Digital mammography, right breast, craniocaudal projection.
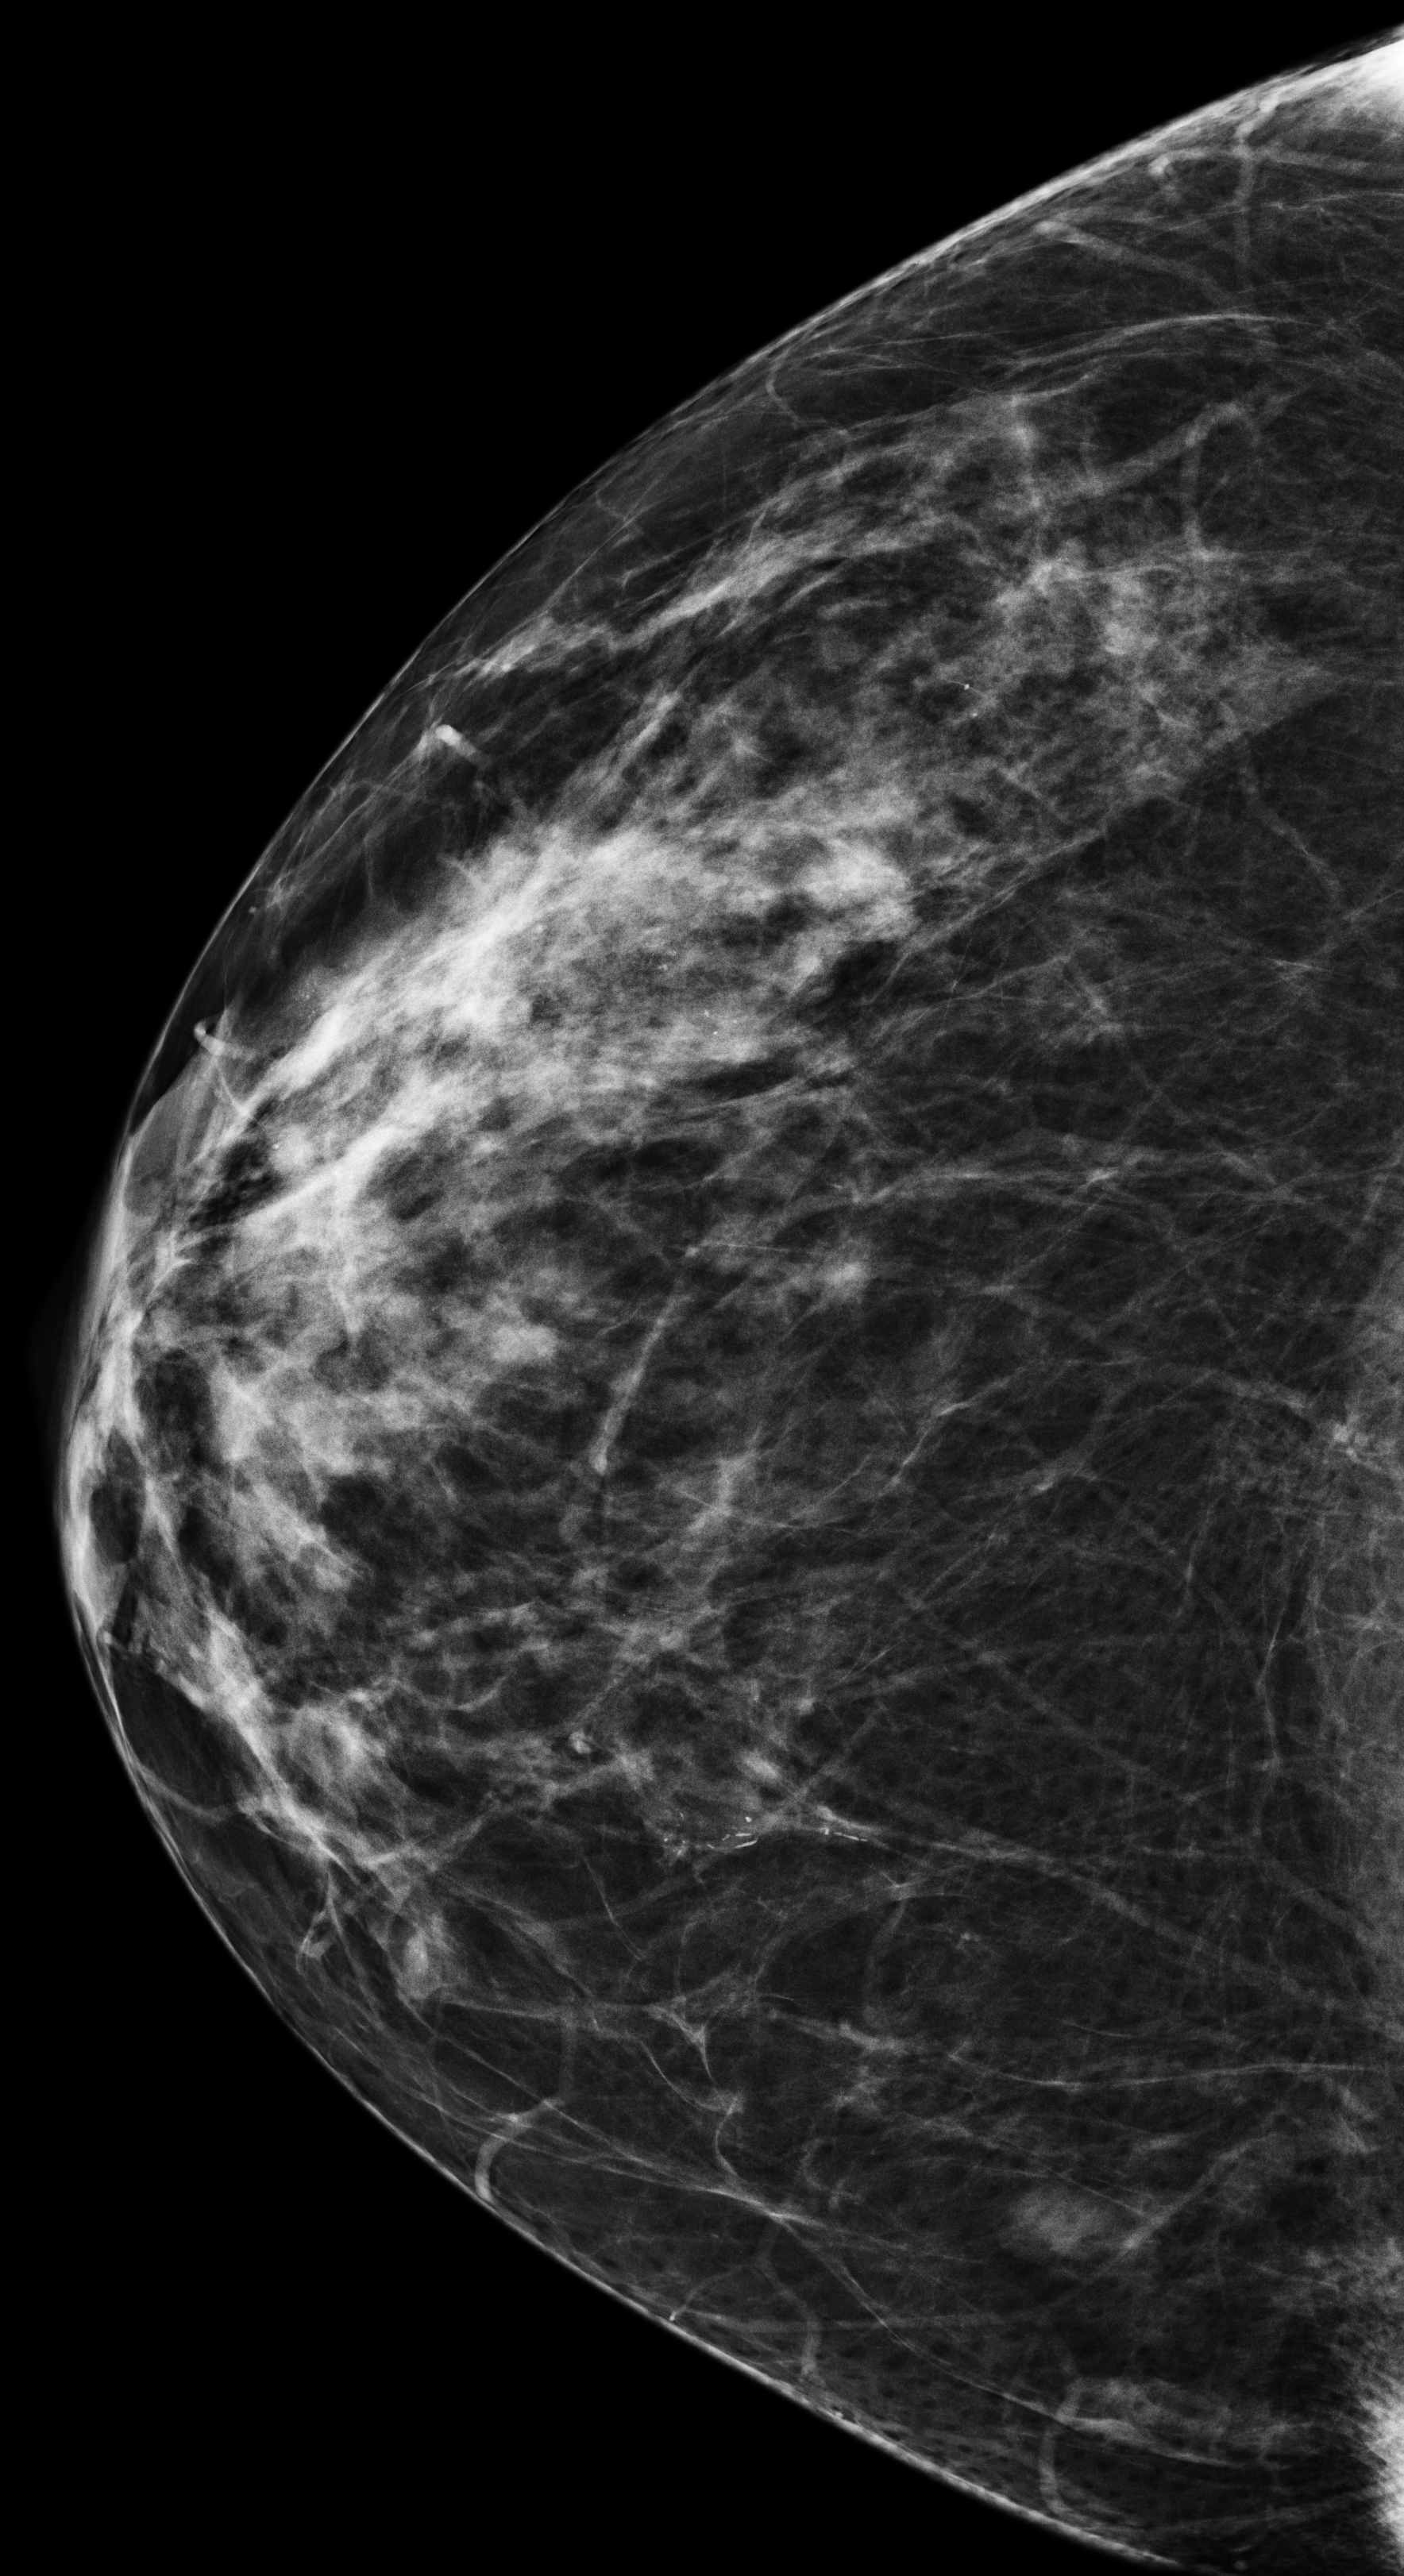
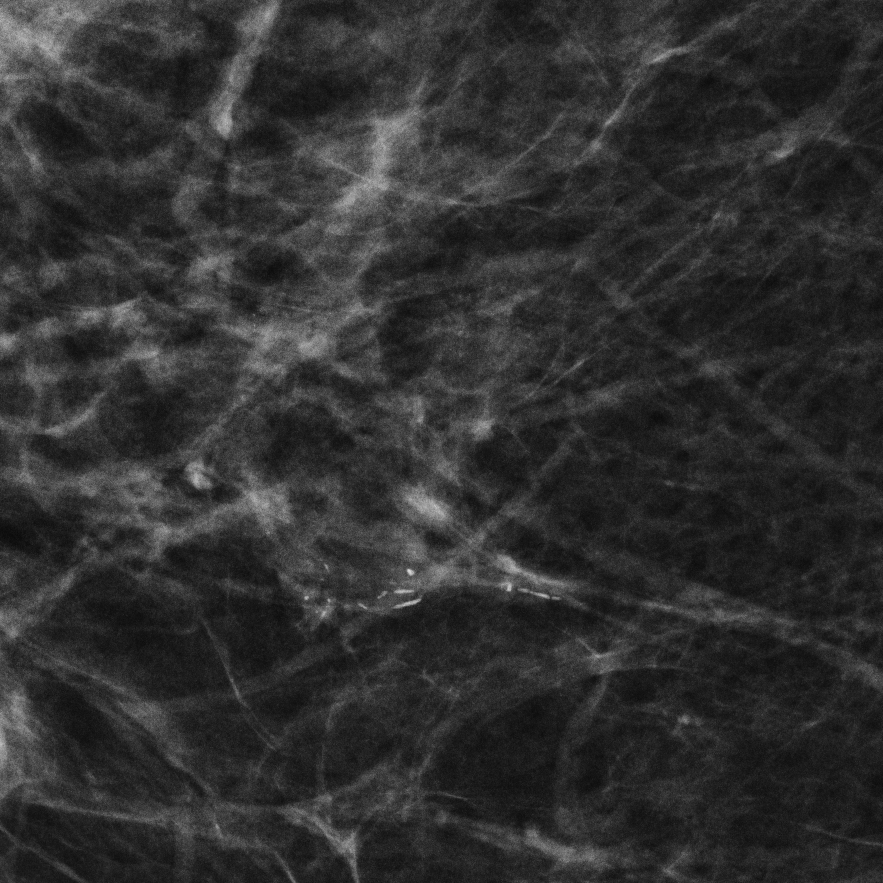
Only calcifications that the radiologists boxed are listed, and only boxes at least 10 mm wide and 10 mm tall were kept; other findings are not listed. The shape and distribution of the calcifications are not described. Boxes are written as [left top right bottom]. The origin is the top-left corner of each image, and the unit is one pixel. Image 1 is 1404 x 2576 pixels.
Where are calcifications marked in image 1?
In image 1, one box marks microcalcifications, at [623 1761 891 1878].
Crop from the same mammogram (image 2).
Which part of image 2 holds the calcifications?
In image 2, the box around the marked calcifications lies at [253 499 590 646].